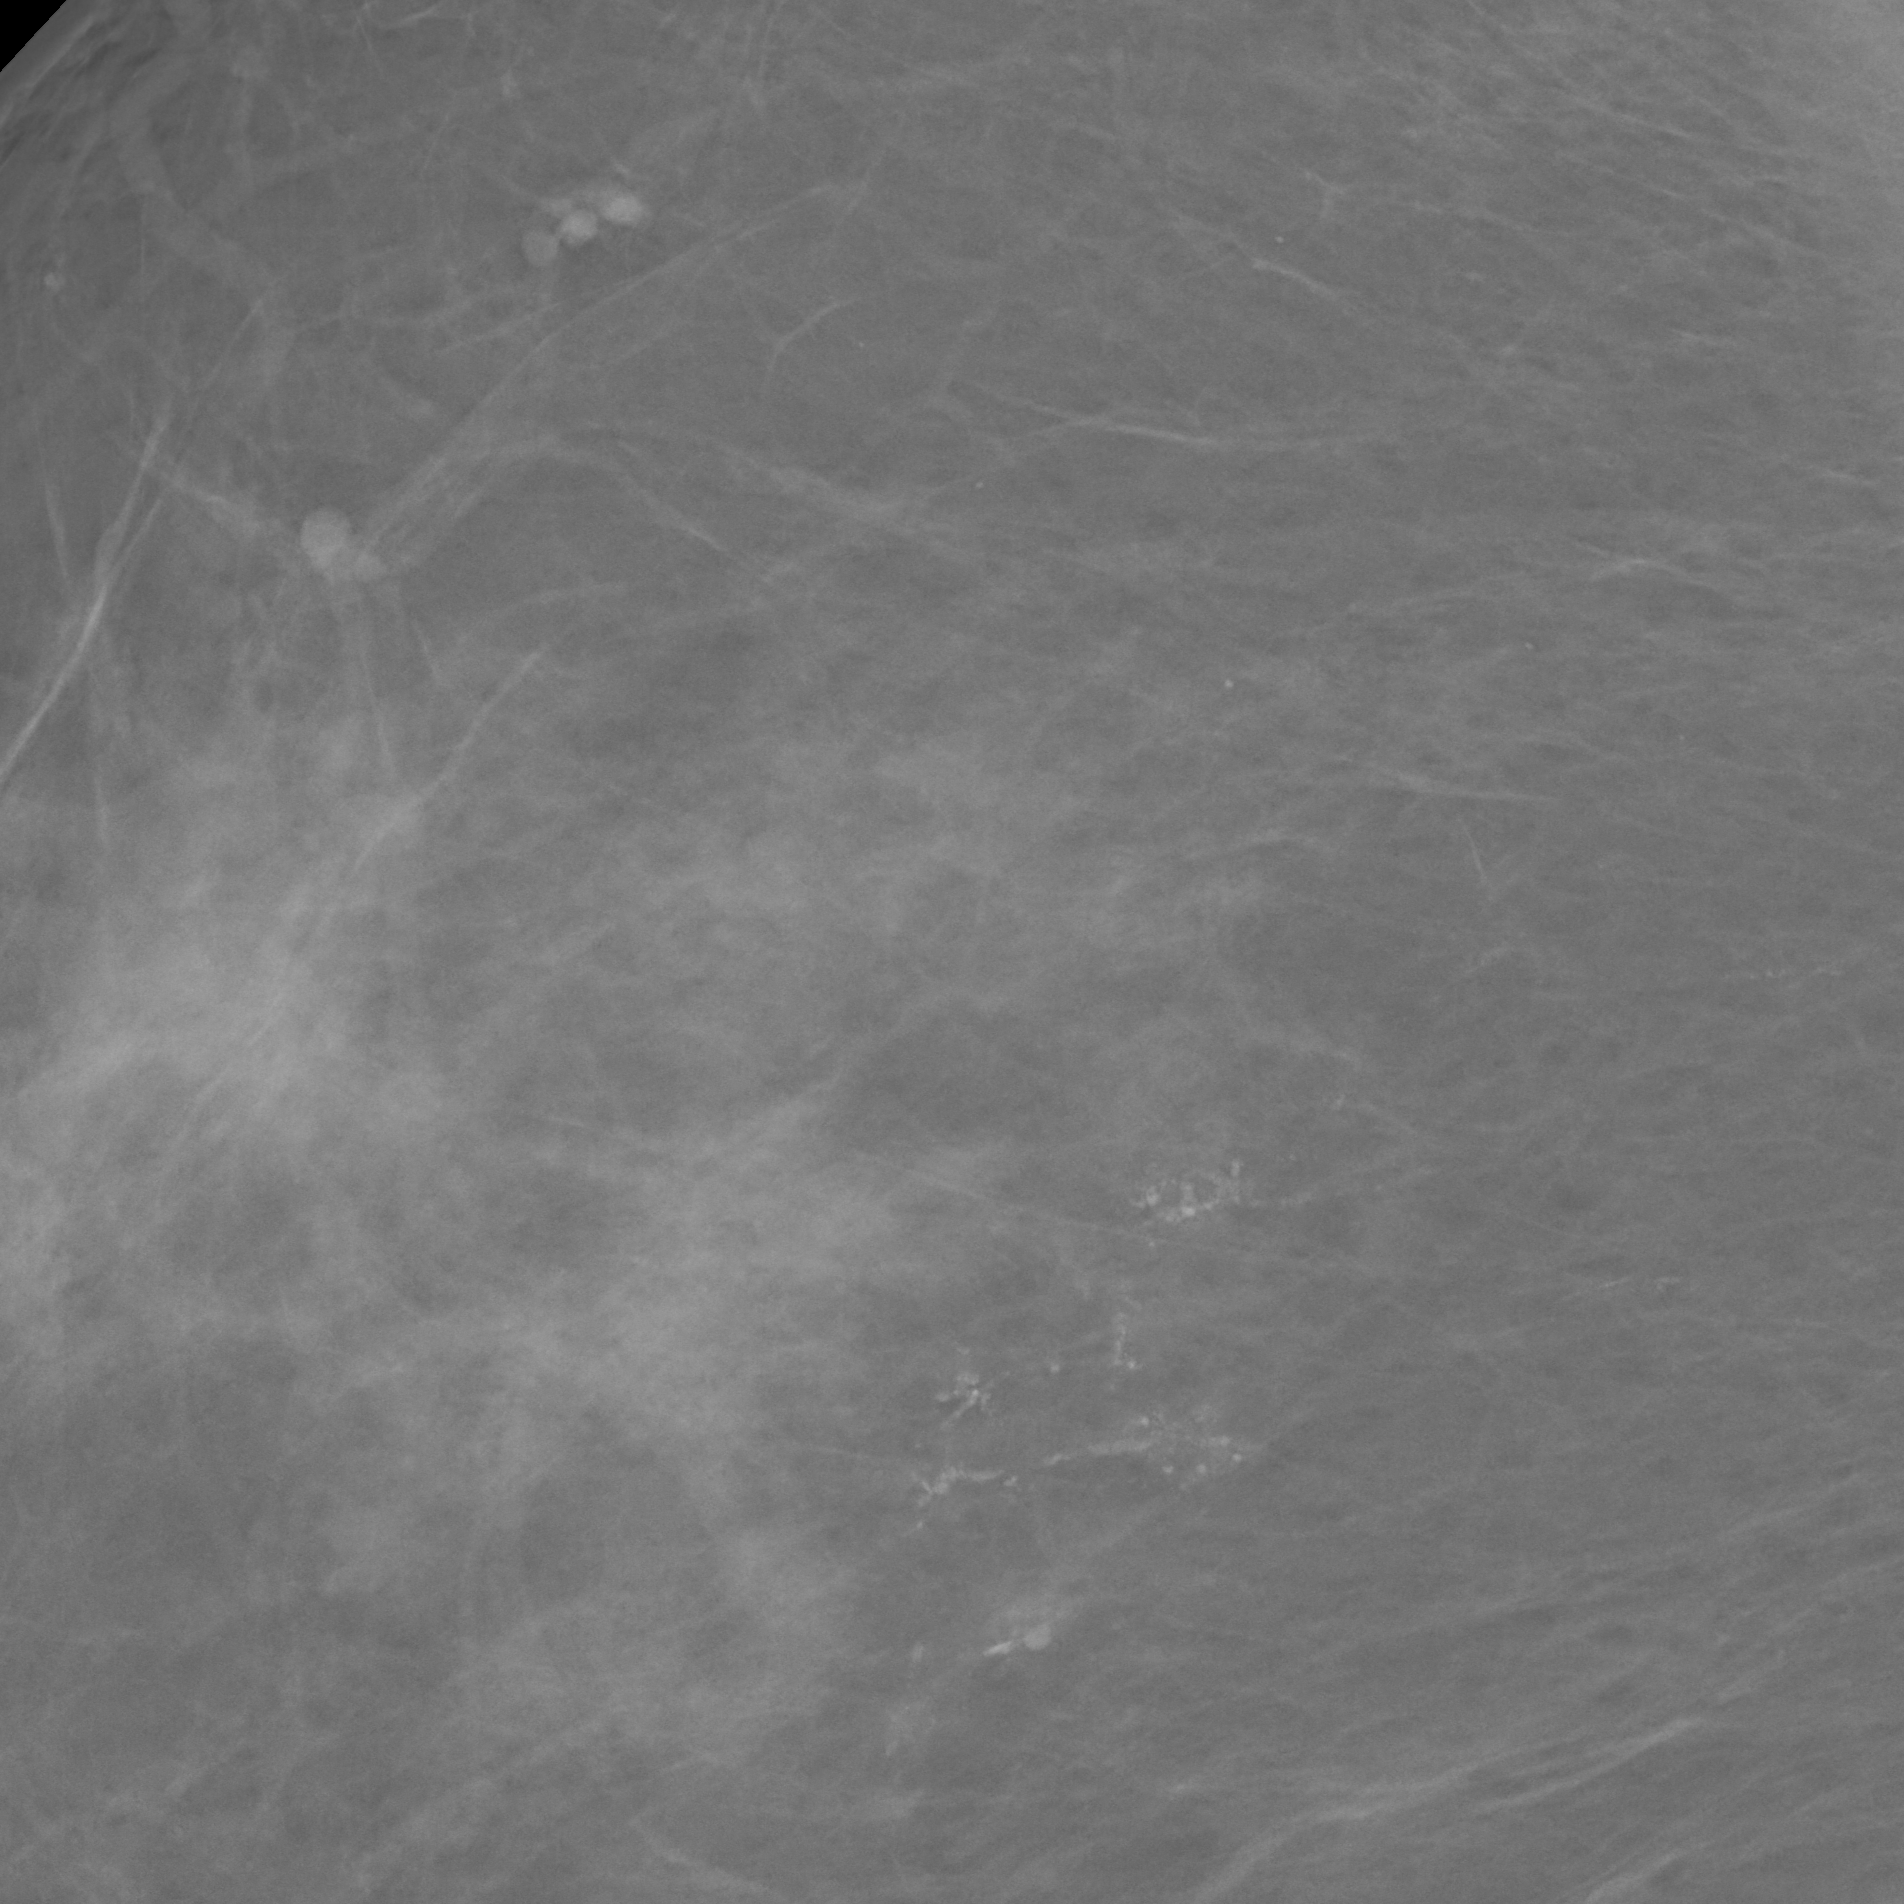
Part of a mammogram, cropped from the full view.
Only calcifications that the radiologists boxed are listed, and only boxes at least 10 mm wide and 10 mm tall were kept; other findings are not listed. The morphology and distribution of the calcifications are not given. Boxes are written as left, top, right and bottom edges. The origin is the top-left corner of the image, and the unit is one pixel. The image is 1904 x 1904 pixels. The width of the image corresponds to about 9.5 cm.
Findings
In the image, one box marks calcifications, at (left=872, top=1156, right=1277, bottom=1775).
The box measures about 20 x 31 mm (width x height).